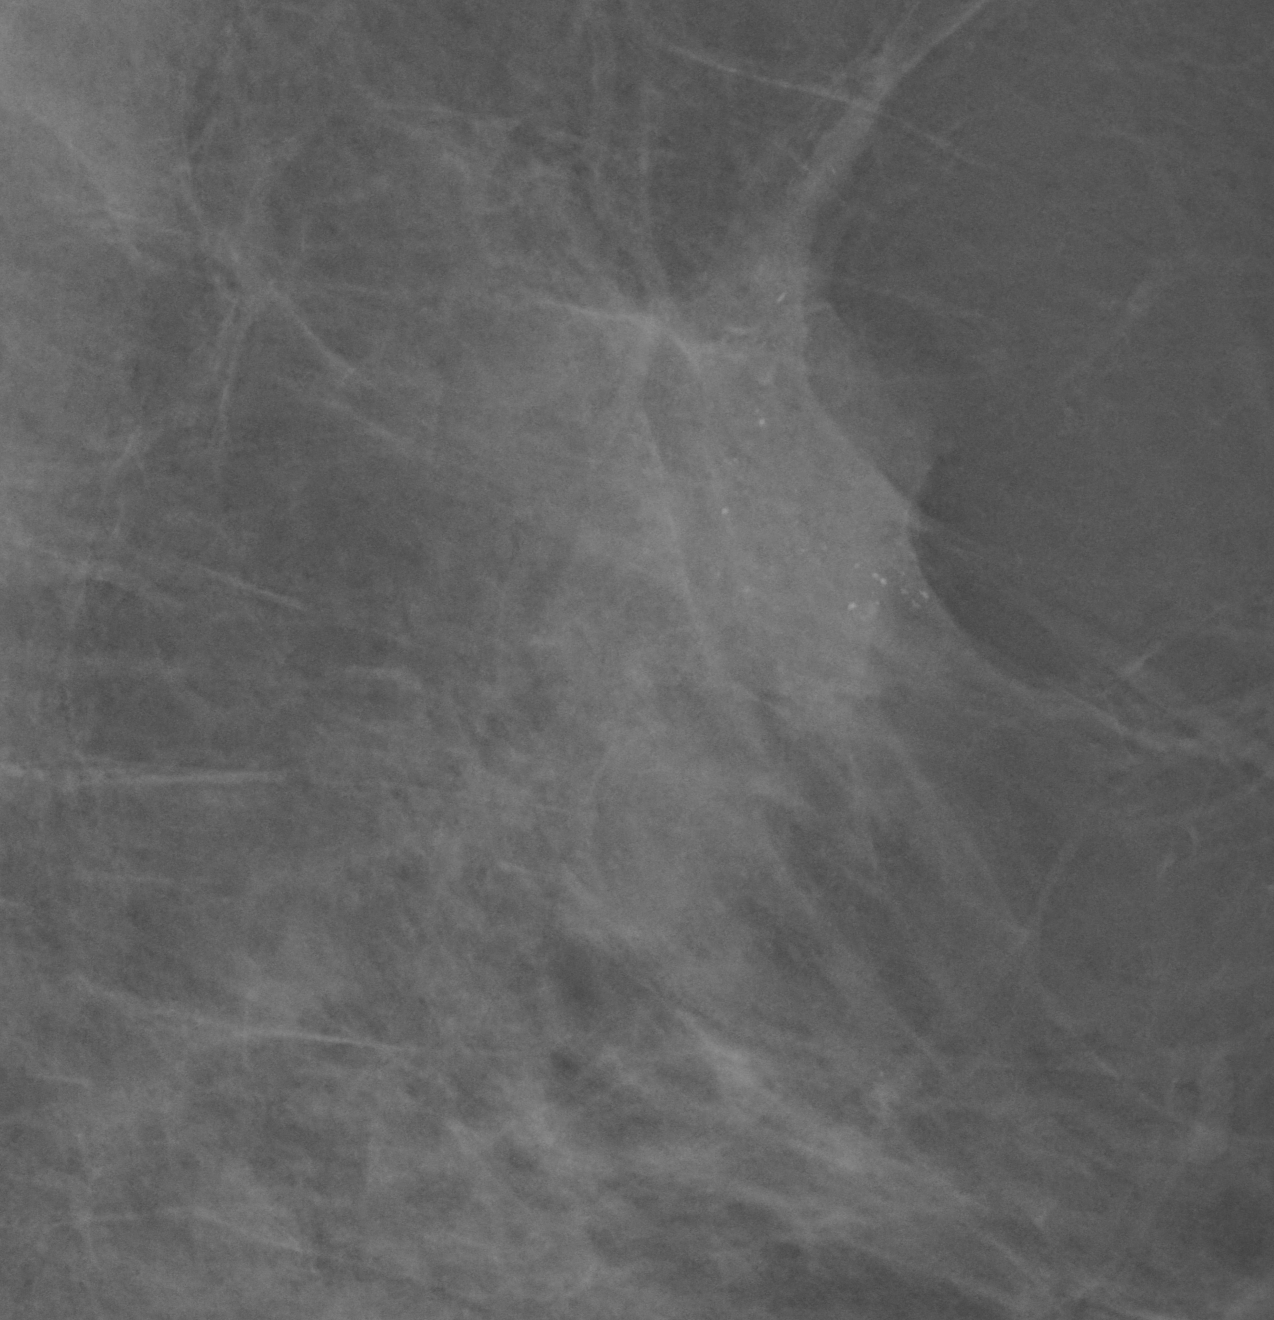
Part of a mammogram, cropped from the full view.
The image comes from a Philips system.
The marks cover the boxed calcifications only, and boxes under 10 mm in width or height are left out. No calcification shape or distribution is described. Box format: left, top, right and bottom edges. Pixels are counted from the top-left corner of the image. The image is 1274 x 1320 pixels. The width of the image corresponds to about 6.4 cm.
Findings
In the image, one box marks microcalcifications, at (left=666, top=265, right=962, bottom=641).
Size of the box: about 15 x 19 mm (width x height).